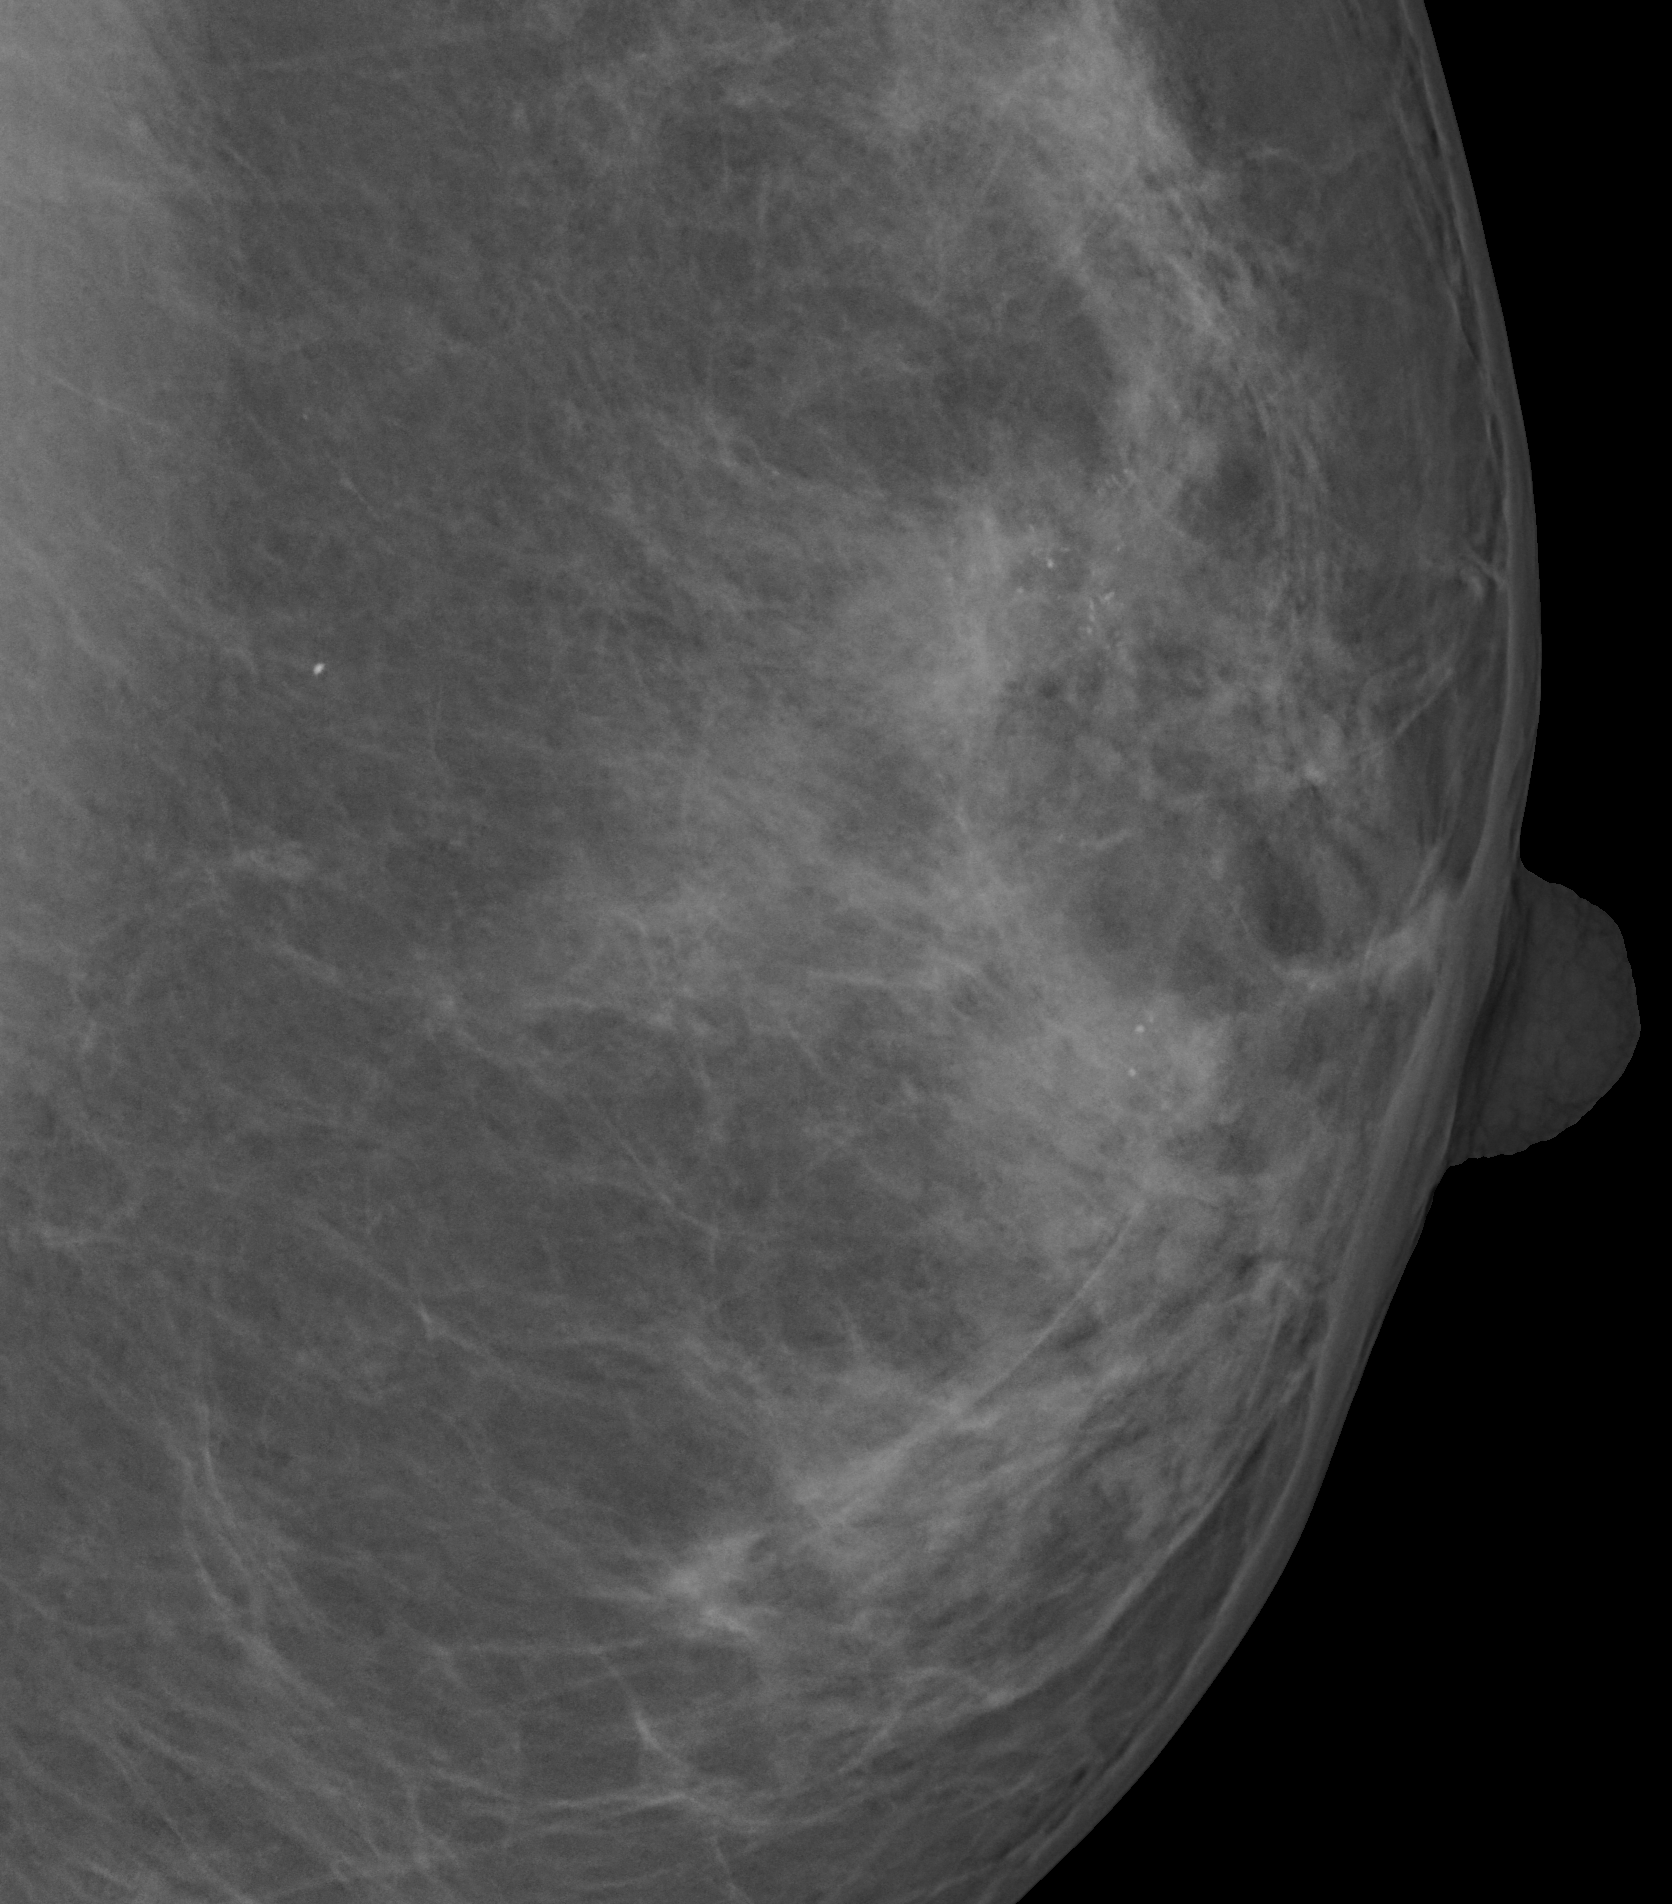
Part of a mammogram, cropped from the full view.
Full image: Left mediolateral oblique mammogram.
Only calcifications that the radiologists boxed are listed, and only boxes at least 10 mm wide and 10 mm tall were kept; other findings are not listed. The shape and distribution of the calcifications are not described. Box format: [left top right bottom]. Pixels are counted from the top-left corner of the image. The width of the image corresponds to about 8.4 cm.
Marked: microcalcifications, at [895 428 1339 1203].
The box measures about 22 x 39 mm (width x height).